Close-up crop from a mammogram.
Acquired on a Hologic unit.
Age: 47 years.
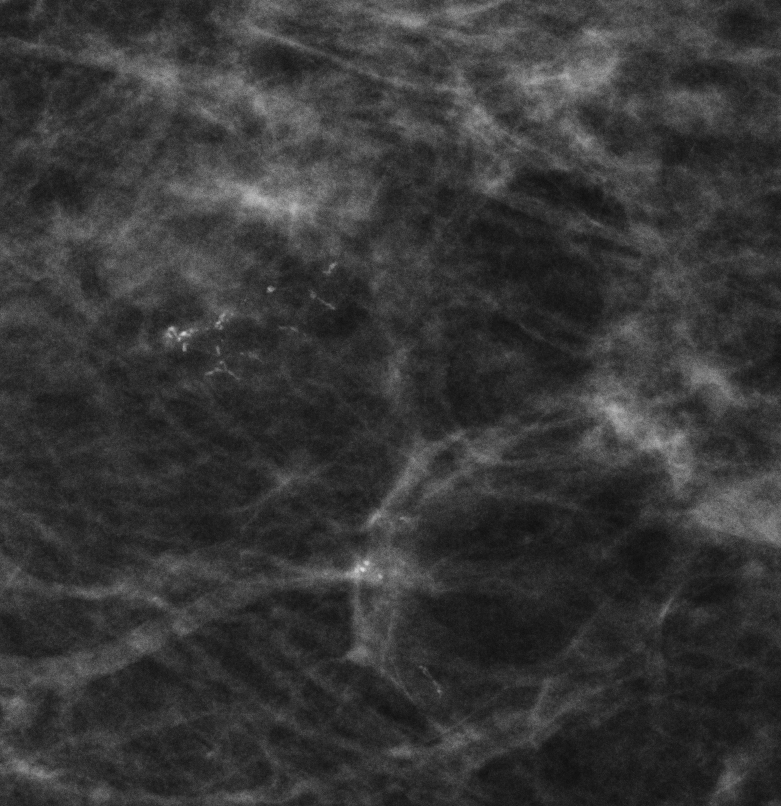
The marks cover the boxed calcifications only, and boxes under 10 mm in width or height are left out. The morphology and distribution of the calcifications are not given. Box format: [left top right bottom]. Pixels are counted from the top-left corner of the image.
Marked: microcalcifications, at [115 224 372 415] and [307 517 498 727].